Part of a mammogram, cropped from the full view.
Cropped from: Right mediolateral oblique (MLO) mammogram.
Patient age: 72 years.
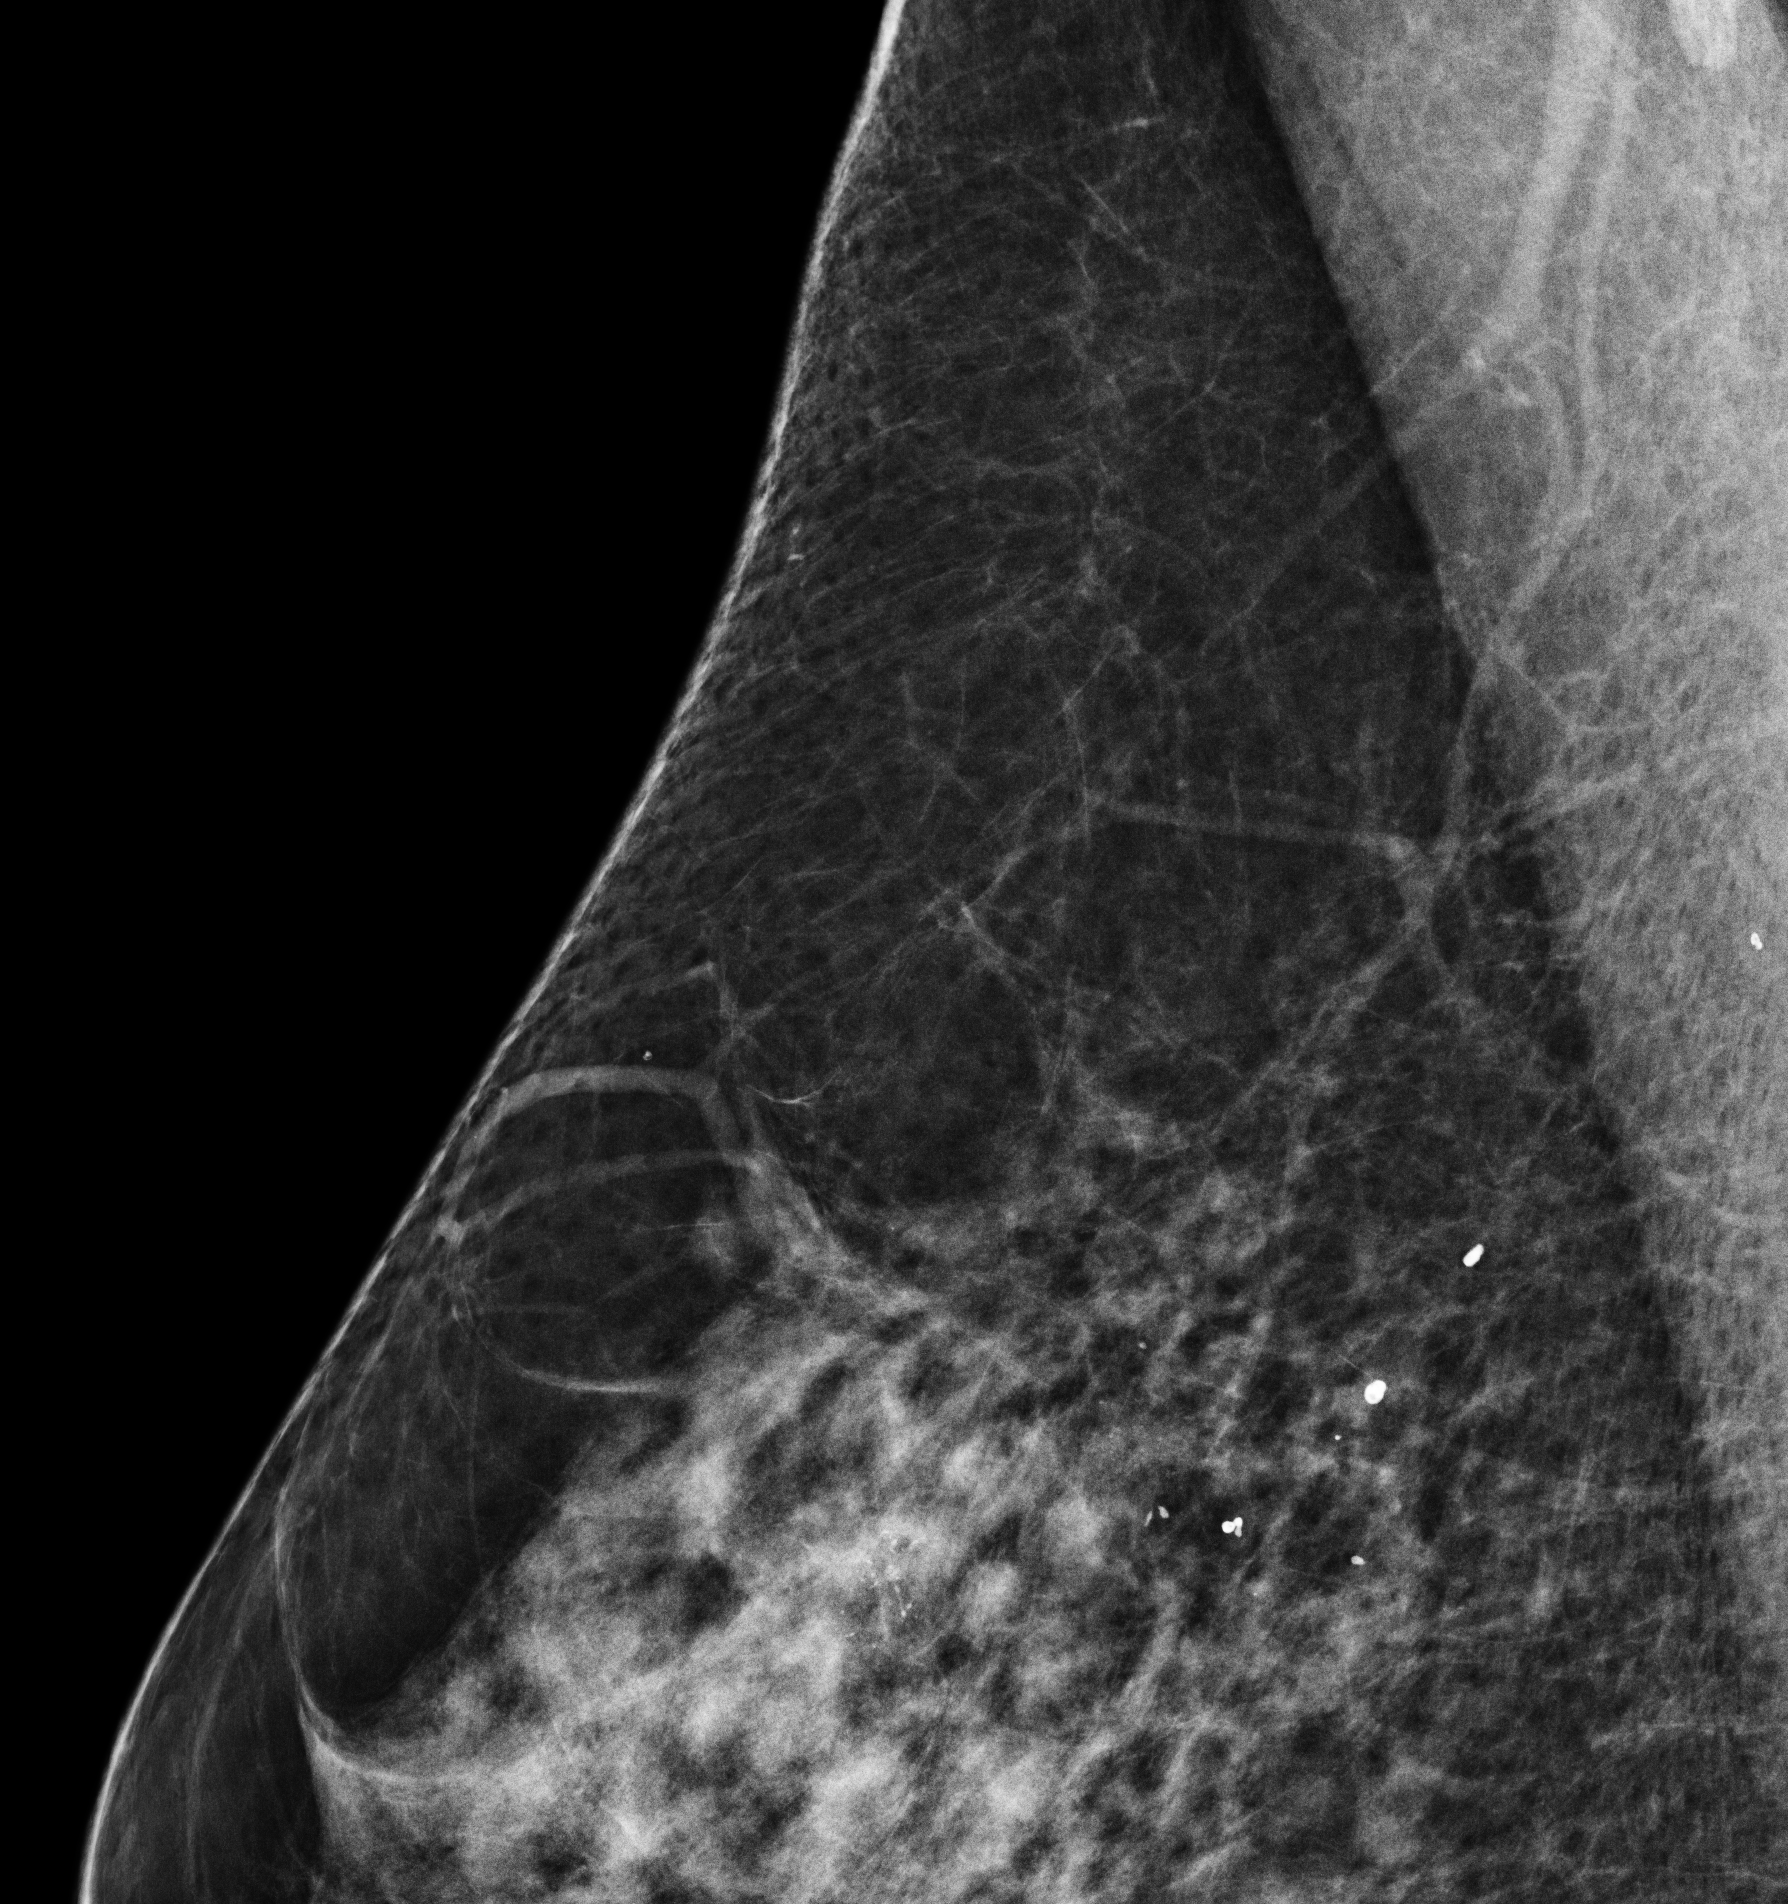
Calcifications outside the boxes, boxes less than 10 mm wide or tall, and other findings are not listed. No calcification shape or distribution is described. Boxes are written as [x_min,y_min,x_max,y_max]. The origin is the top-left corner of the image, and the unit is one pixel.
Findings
Marked: calcifications, at [747,1492,987,1724] and [1038,1366,1269,1552].